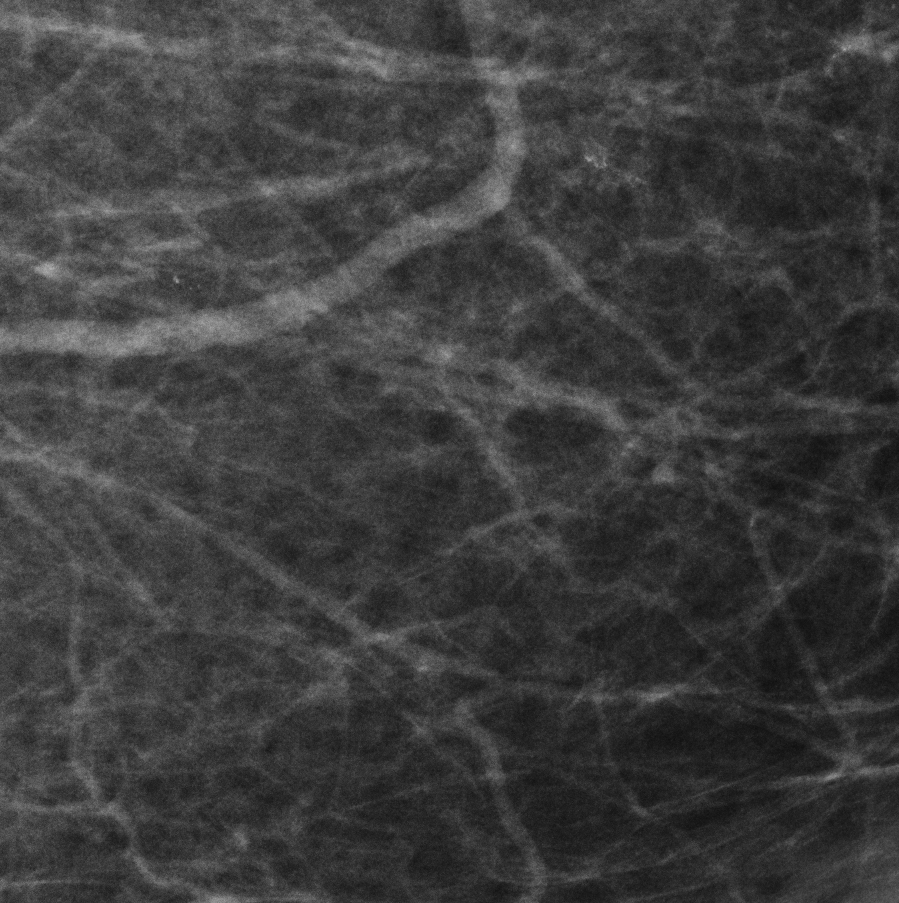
Cropped detail of a digital mammogram.
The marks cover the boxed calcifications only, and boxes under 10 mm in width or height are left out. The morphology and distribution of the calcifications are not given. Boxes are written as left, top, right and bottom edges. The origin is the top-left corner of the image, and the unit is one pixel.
Marked microcalcifications: (left=529, top=84, right=689, bottom=259)